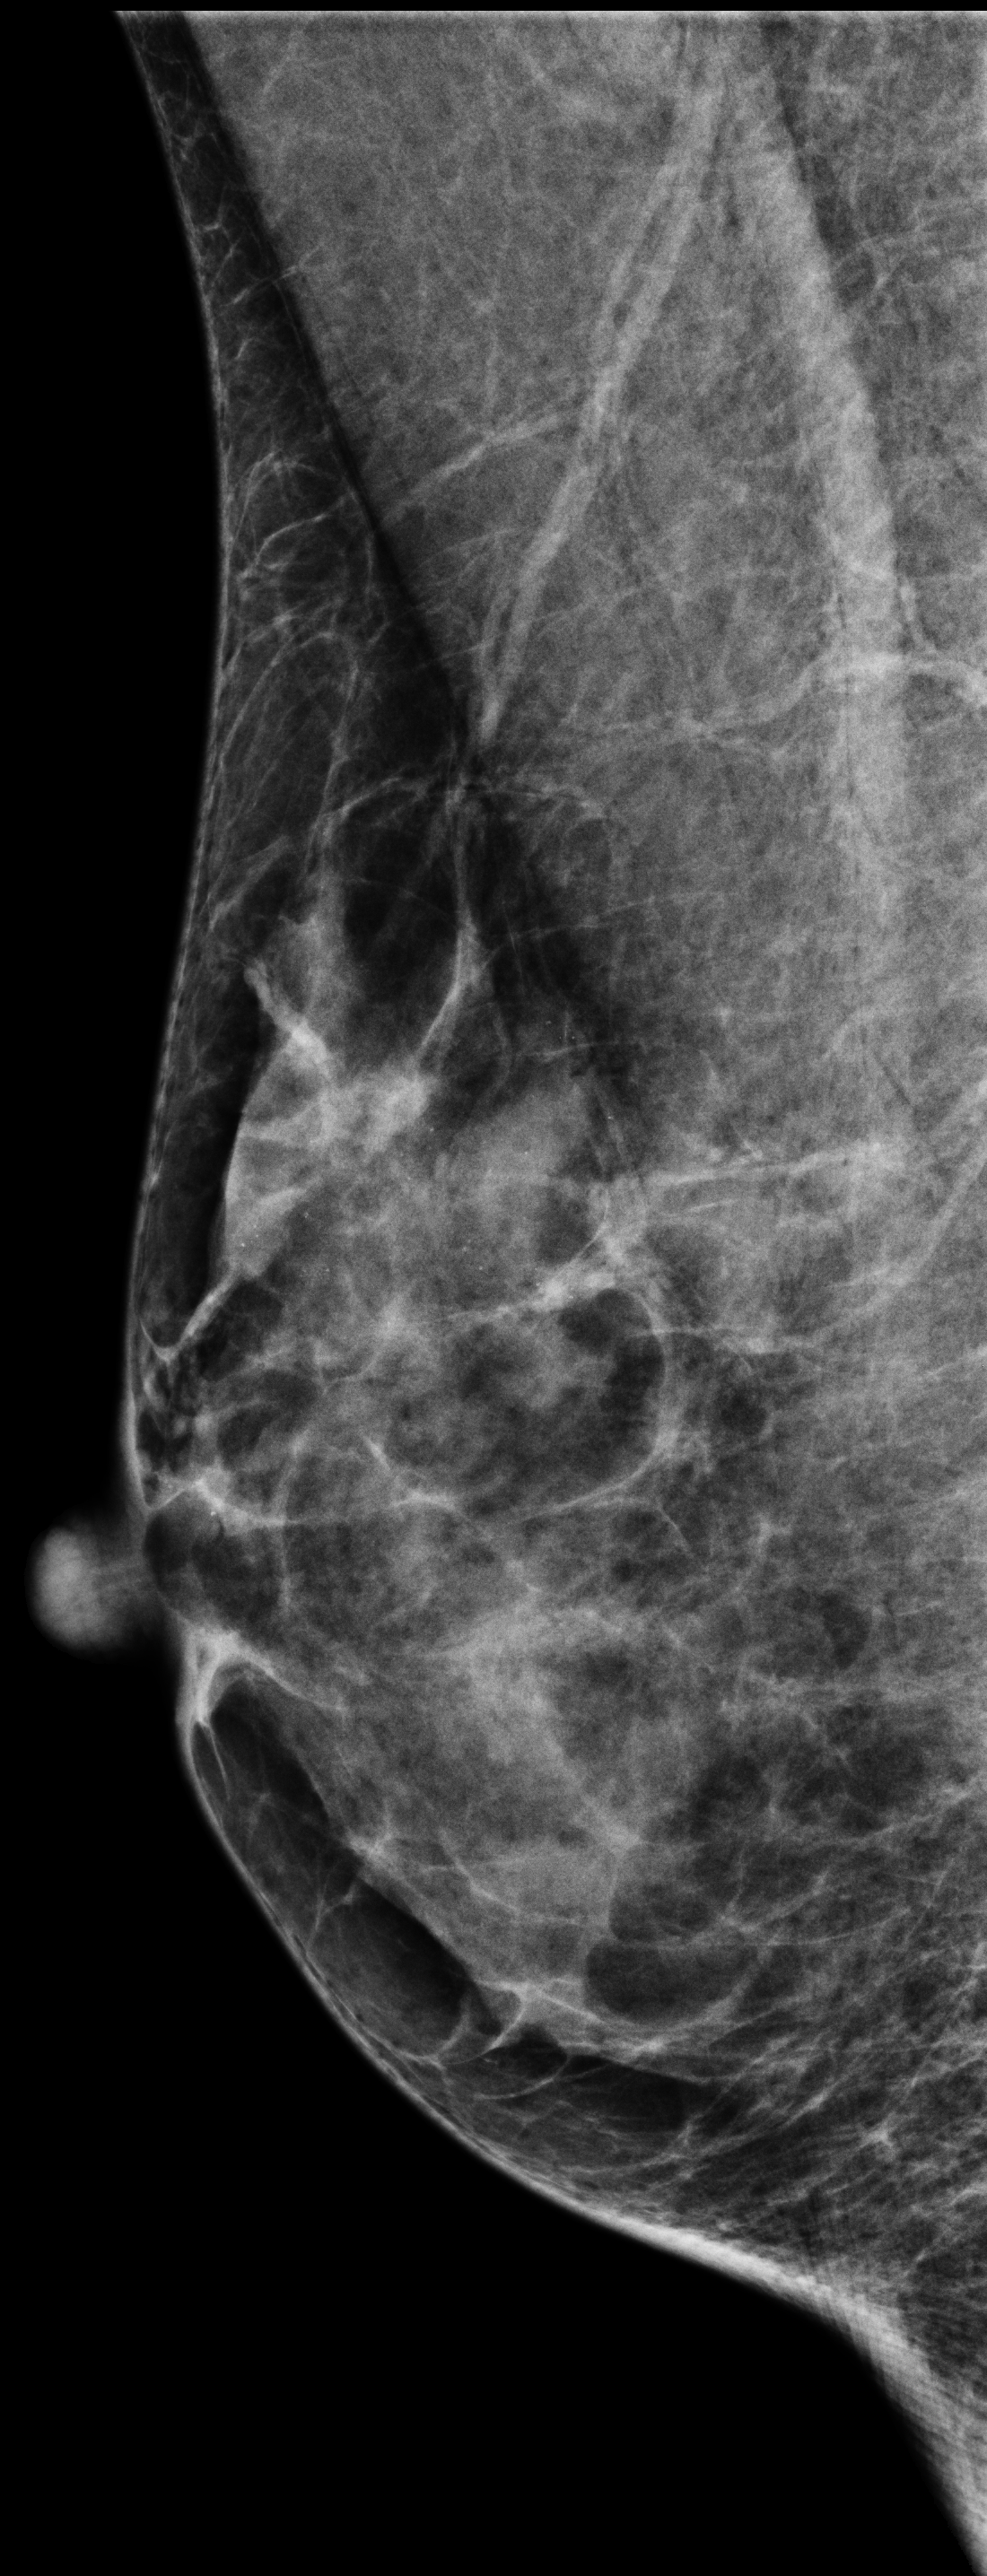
Examination: mammography. Right breast, mediolateral oblique (MLO) view.
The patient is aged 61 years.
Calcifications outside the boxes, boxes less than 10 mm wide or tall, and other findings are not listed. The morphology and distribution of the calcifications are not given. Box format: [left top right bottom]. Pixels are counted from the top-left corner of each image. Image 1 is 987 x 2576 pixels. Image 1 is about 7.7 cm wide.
Marked in image 1: calcifications, at [242 1079 574 1329].
Size of the box: about 26 x 20 mm (width x height).
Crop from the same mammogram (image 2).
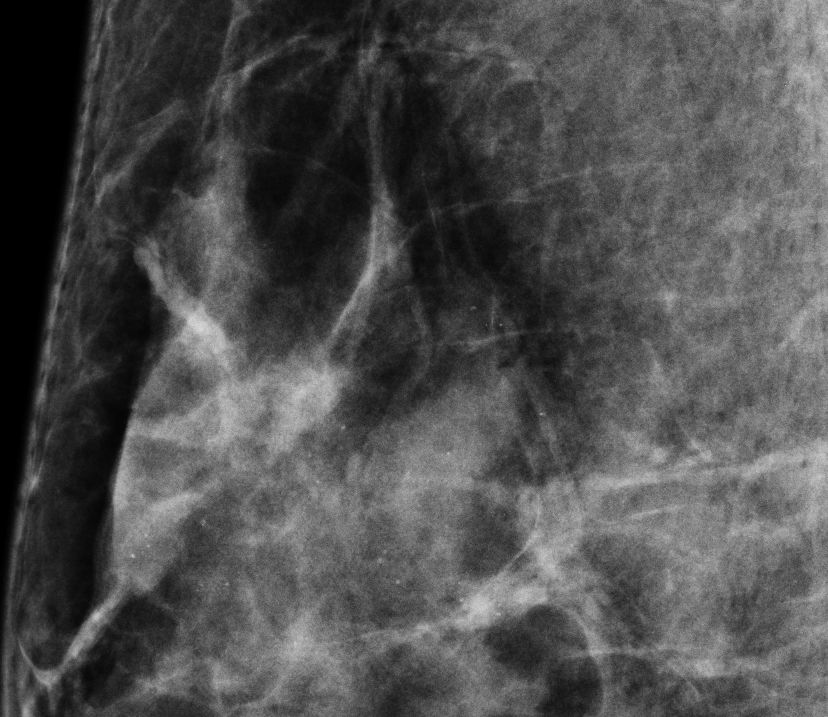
In image 2, the box around the marked calcifications lies at [132 371 502 650].